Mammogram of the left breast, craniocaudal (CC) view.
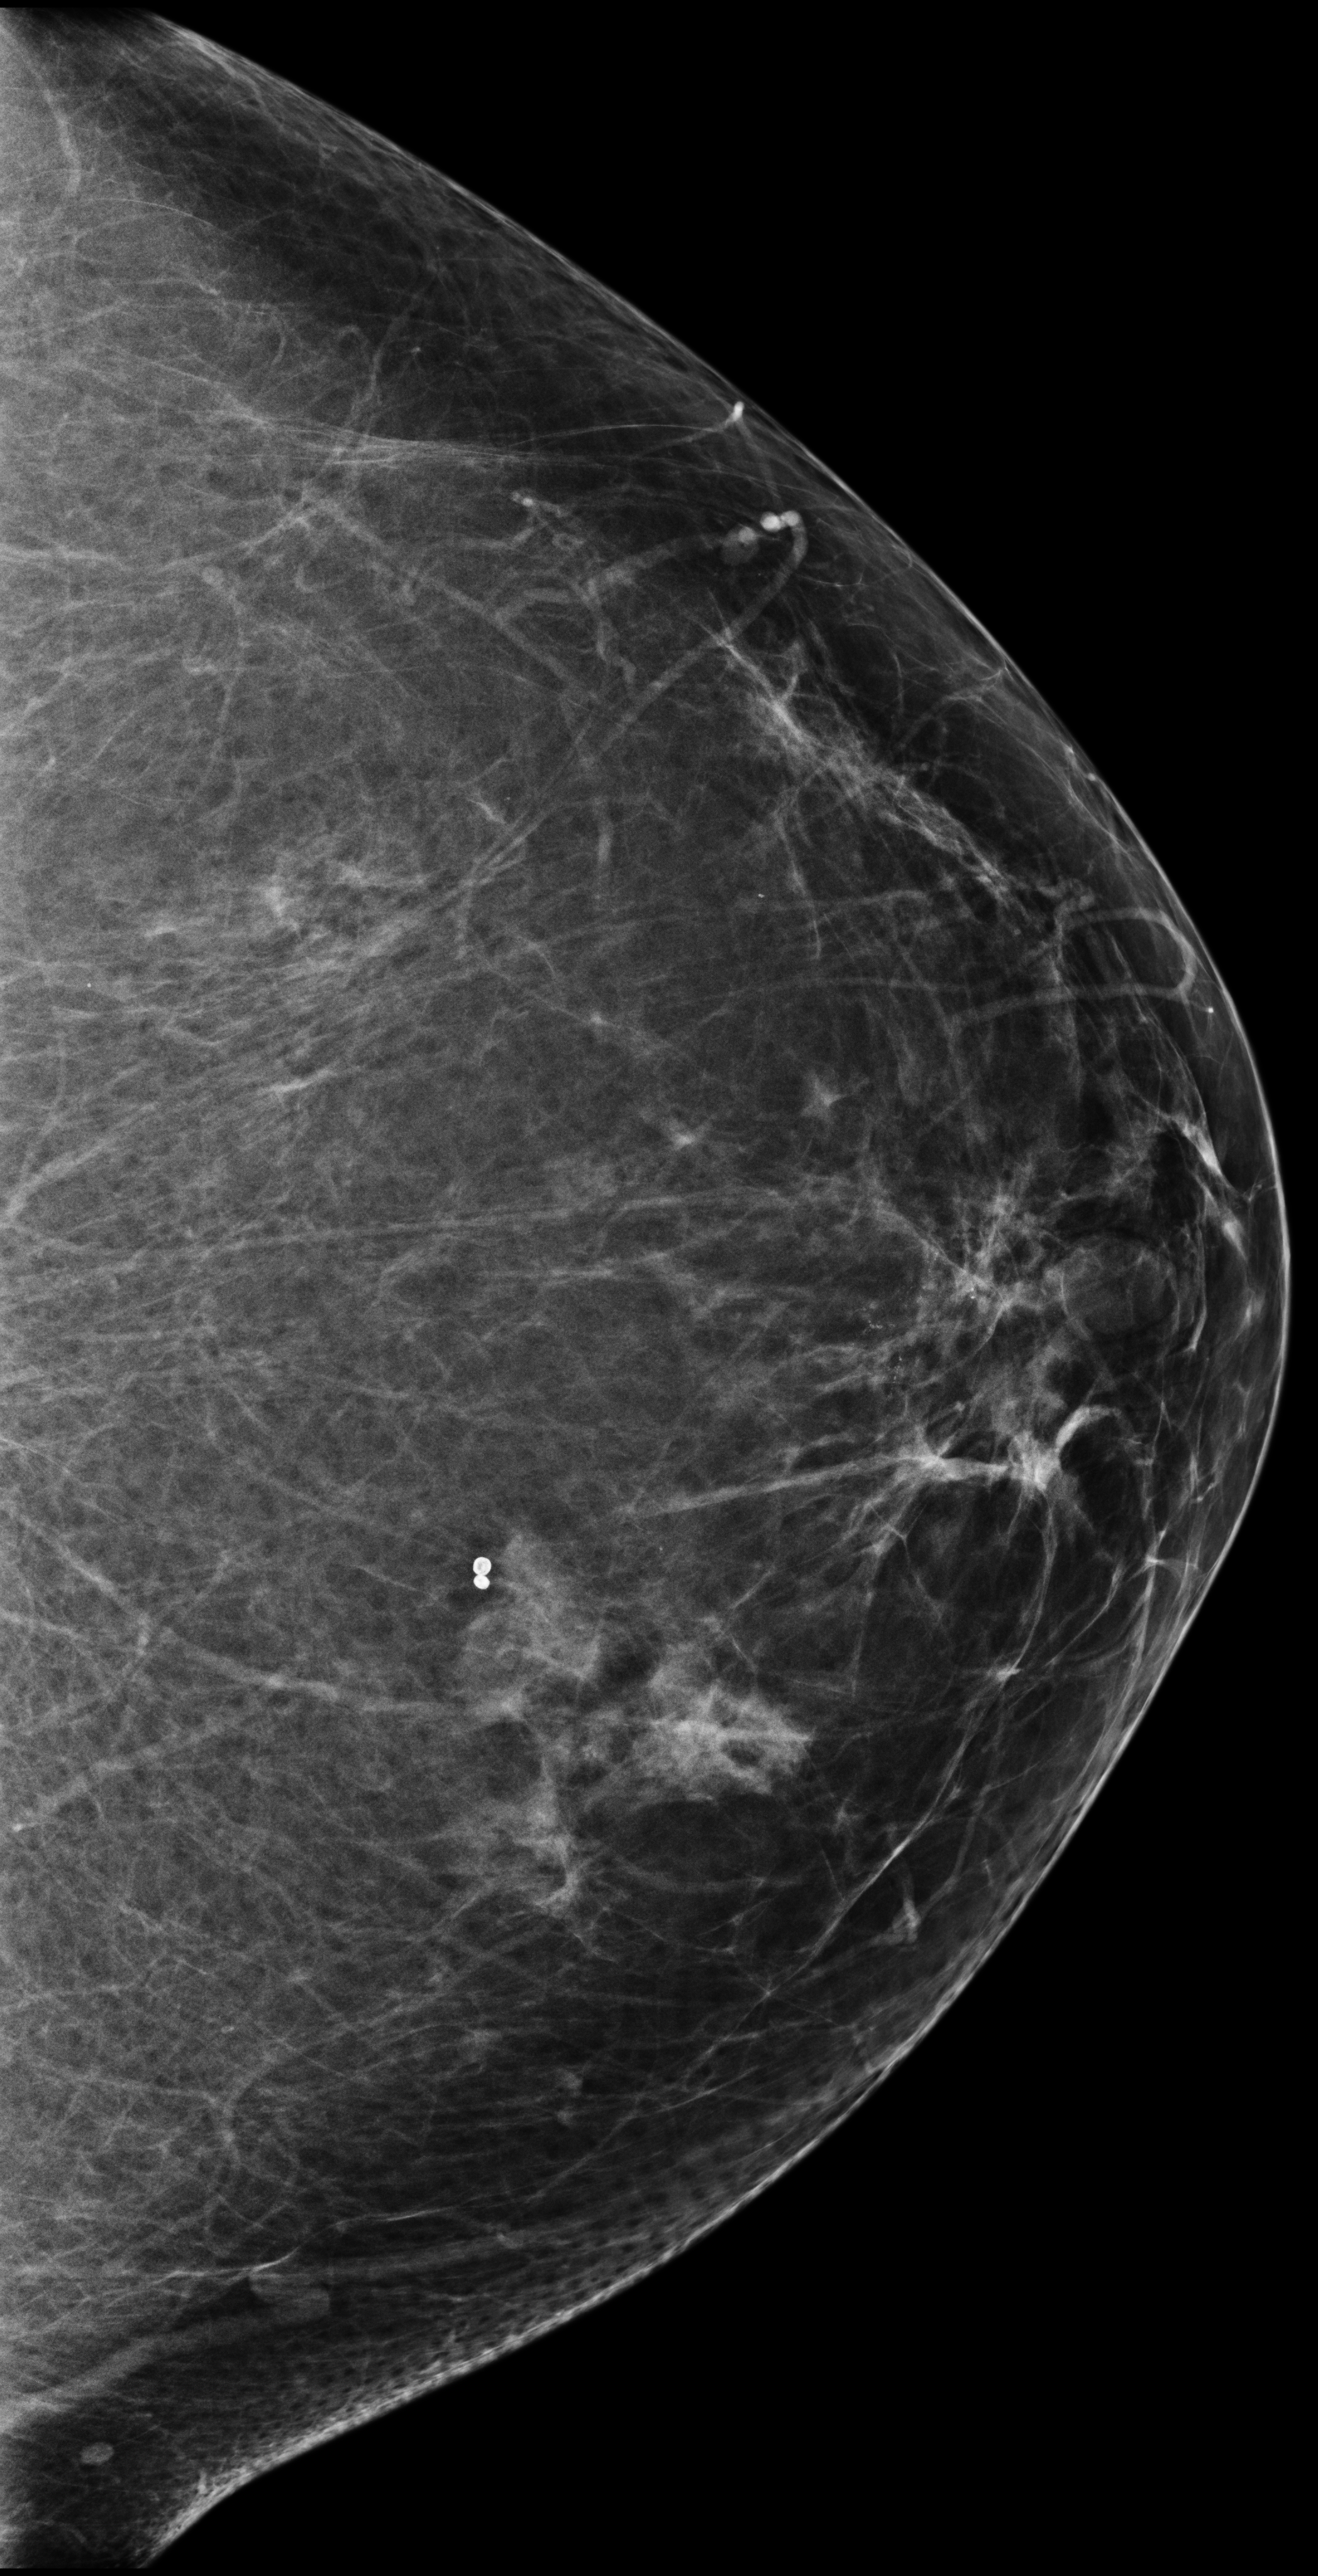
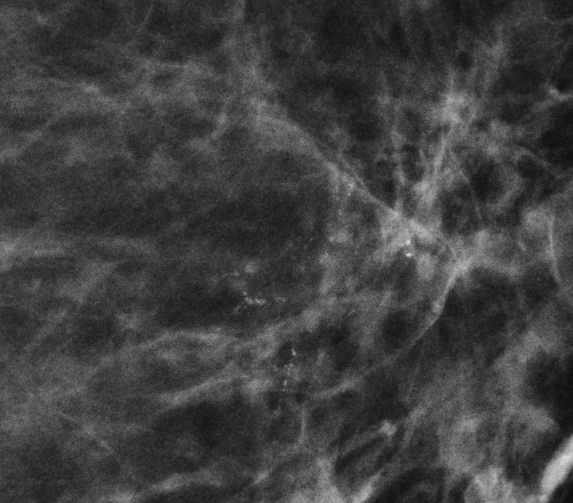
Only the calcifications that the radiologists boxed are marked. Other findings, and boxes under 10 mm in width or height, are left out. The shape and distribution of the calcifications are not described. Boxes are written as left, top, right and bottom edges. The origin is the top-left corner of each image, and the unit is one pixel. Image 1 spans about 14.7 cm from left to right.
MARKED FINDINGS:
Microcalcifications are marked in image 1 (one box): (left=851, top=1276, right=1006, bottom=1380).
Size of the box: about 17 x 12 mm (width x height).
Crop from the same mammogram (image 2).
The marked calcifications lie within (left=215, top=221, right=462, bottom=386) in image 2.